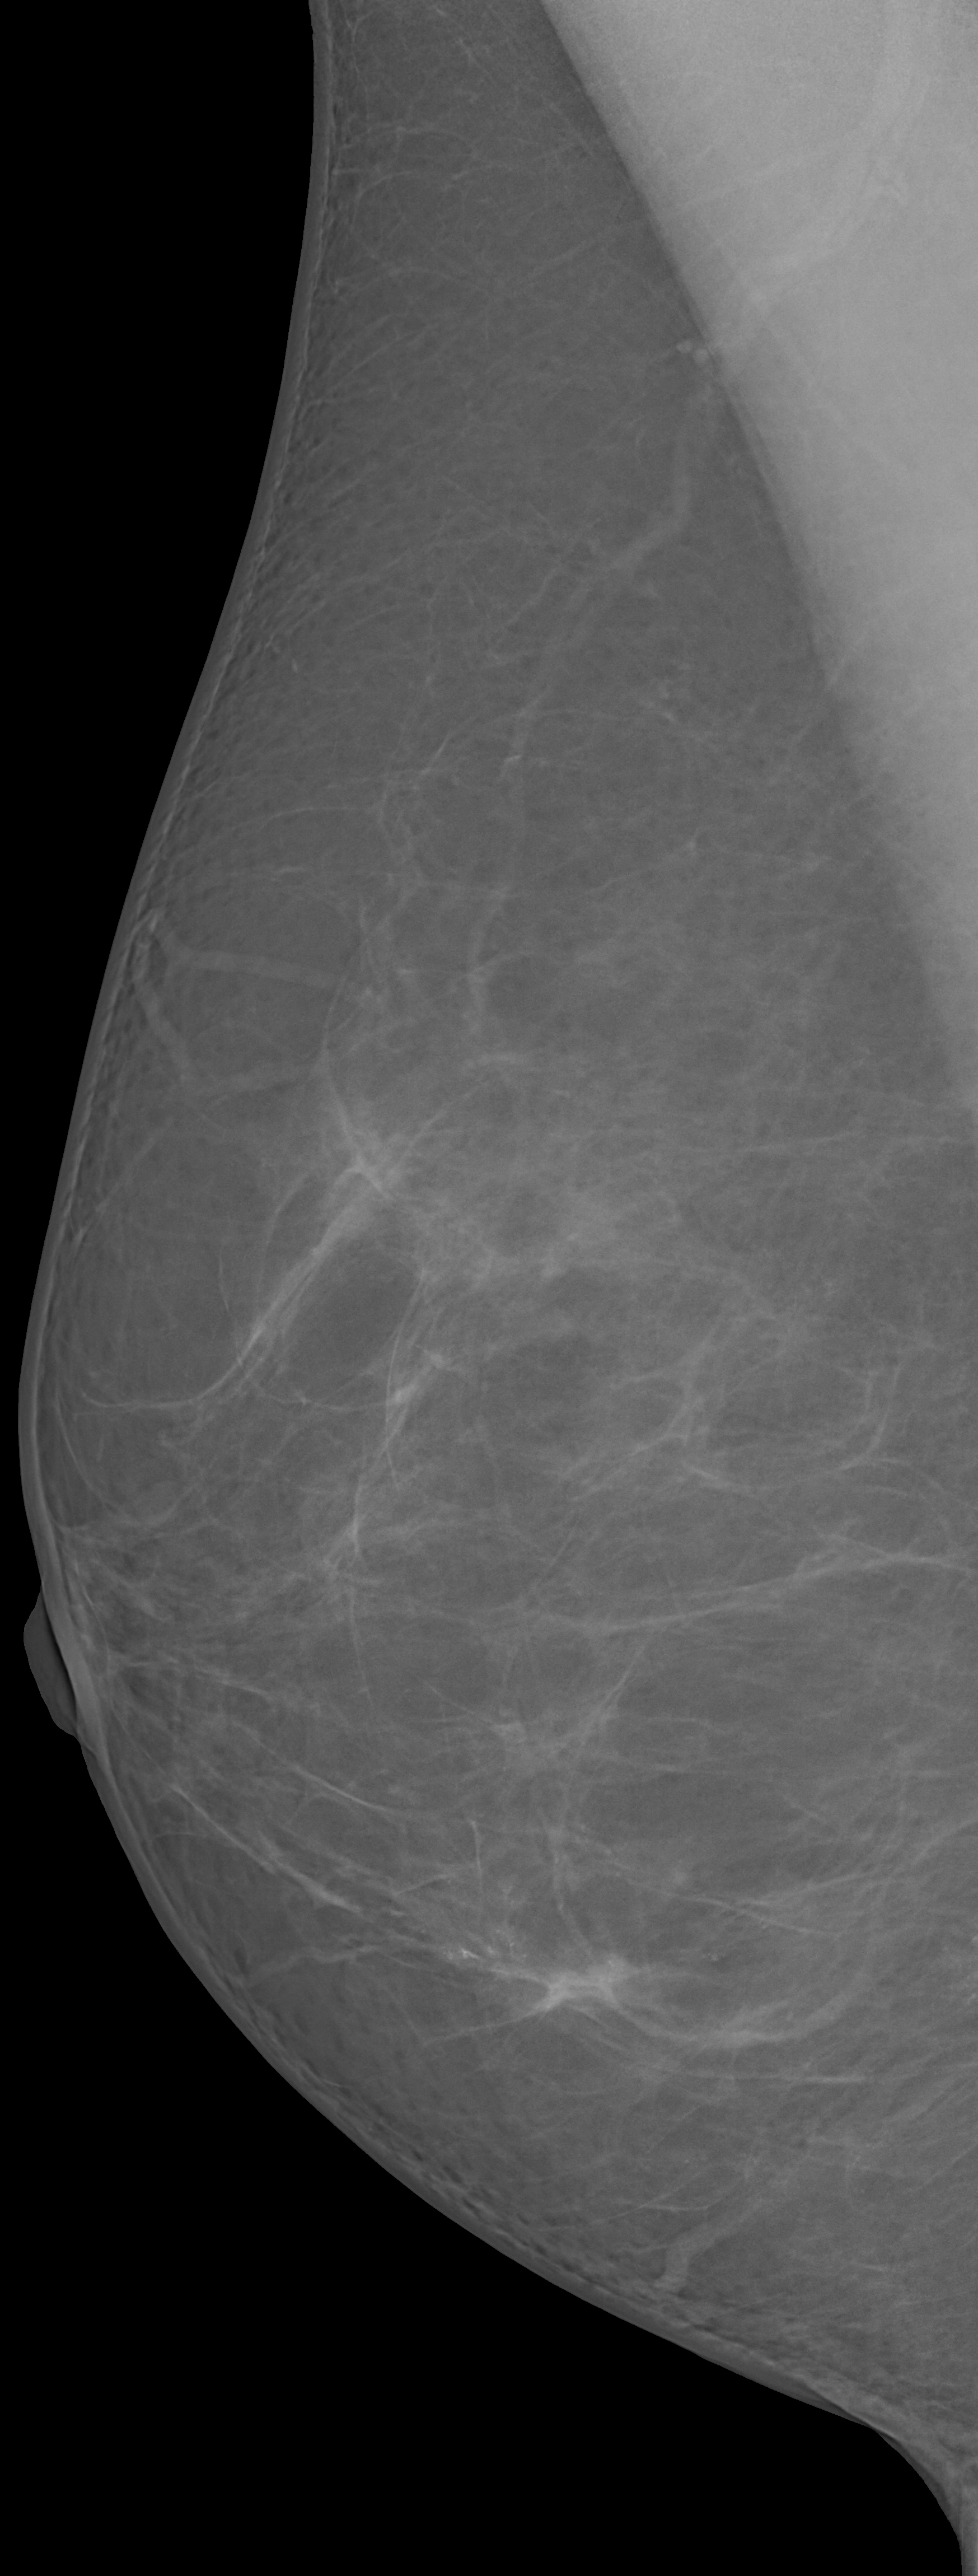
Mammogram of the right breast, mediolateral oblique (MLO) view.
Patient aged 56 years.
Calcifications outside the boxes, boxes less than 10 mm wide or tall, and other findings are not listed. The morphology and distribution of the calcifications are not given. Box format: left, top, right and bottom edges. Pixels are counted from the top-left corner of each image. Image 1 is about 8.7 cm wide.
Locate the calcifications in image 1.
Calcifications are marked in image 1 (one box): (left=418, top=1859, right=705, bottom=2027).
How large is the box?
Size of the box: about 26 x 15 mm (width x height).
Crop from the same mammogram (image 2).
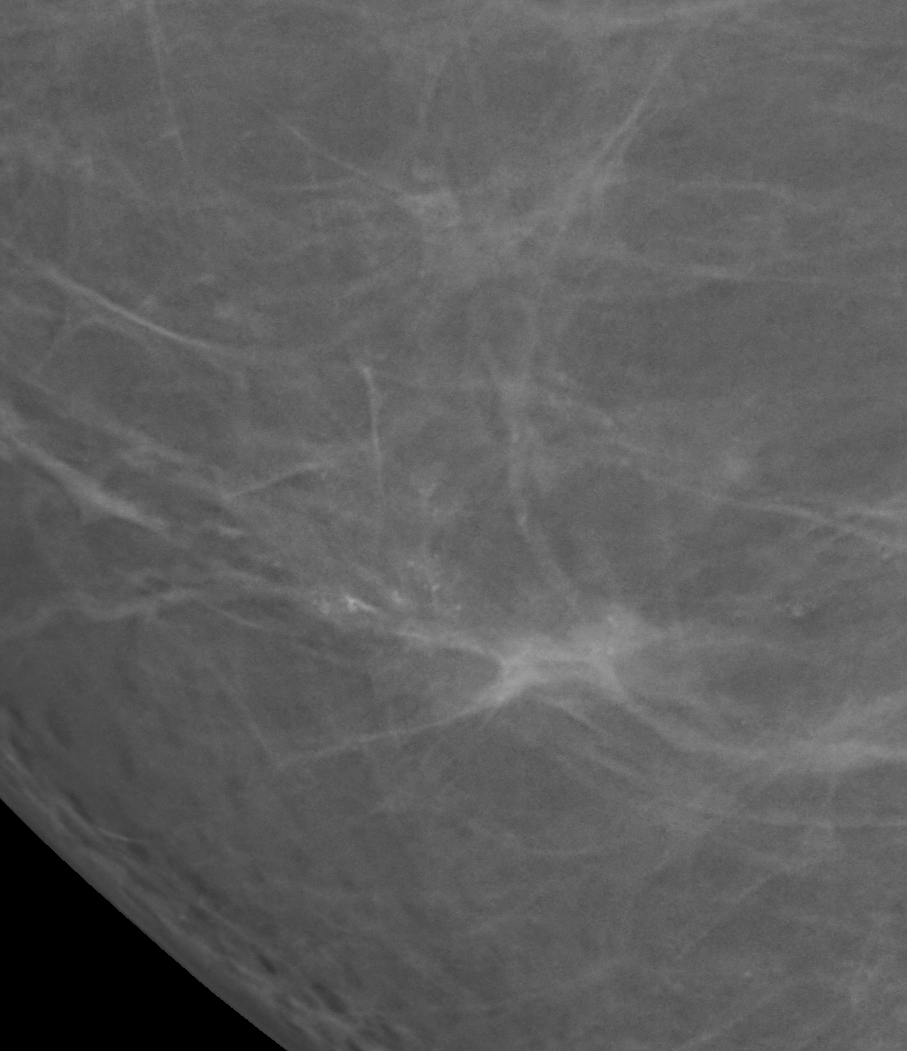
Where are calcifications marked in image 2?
The marked calcifications lie within (left=267, top=435, right=781, bottom=735) in image 2.